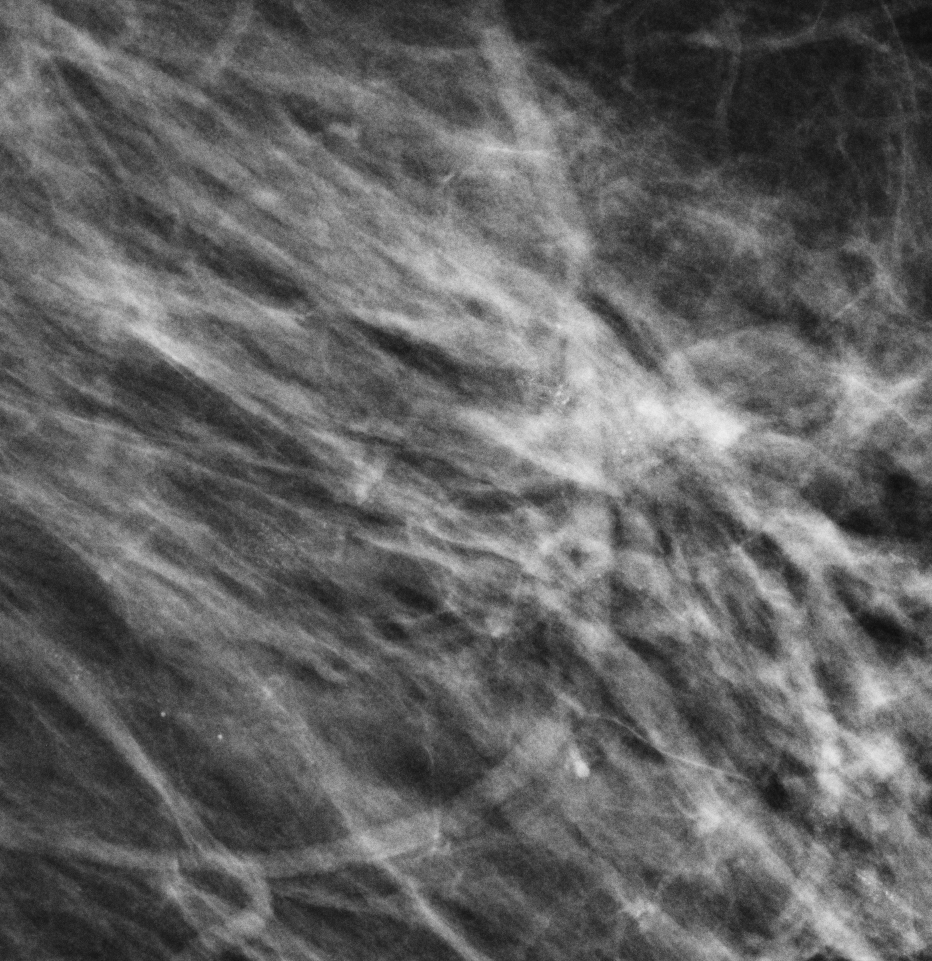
Close-up crop from a mammogram.
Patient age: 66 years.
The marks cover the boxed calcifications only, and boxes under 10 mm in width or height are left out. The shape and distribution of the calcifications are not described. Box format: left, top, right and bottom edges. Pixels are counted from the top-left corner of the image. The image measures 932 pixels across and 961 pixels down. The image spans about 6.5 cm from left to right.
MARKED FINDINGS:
In the image, two boxes mark calcifications, at {"left": 5, "top": 612, "right": 279, "bottom": 793} and {"left": 487, "top": 297, "right": 715, "bottom": 491}.
Size of the boxes: about 19 x 13 mm and 16 x 14 mm (width x height).